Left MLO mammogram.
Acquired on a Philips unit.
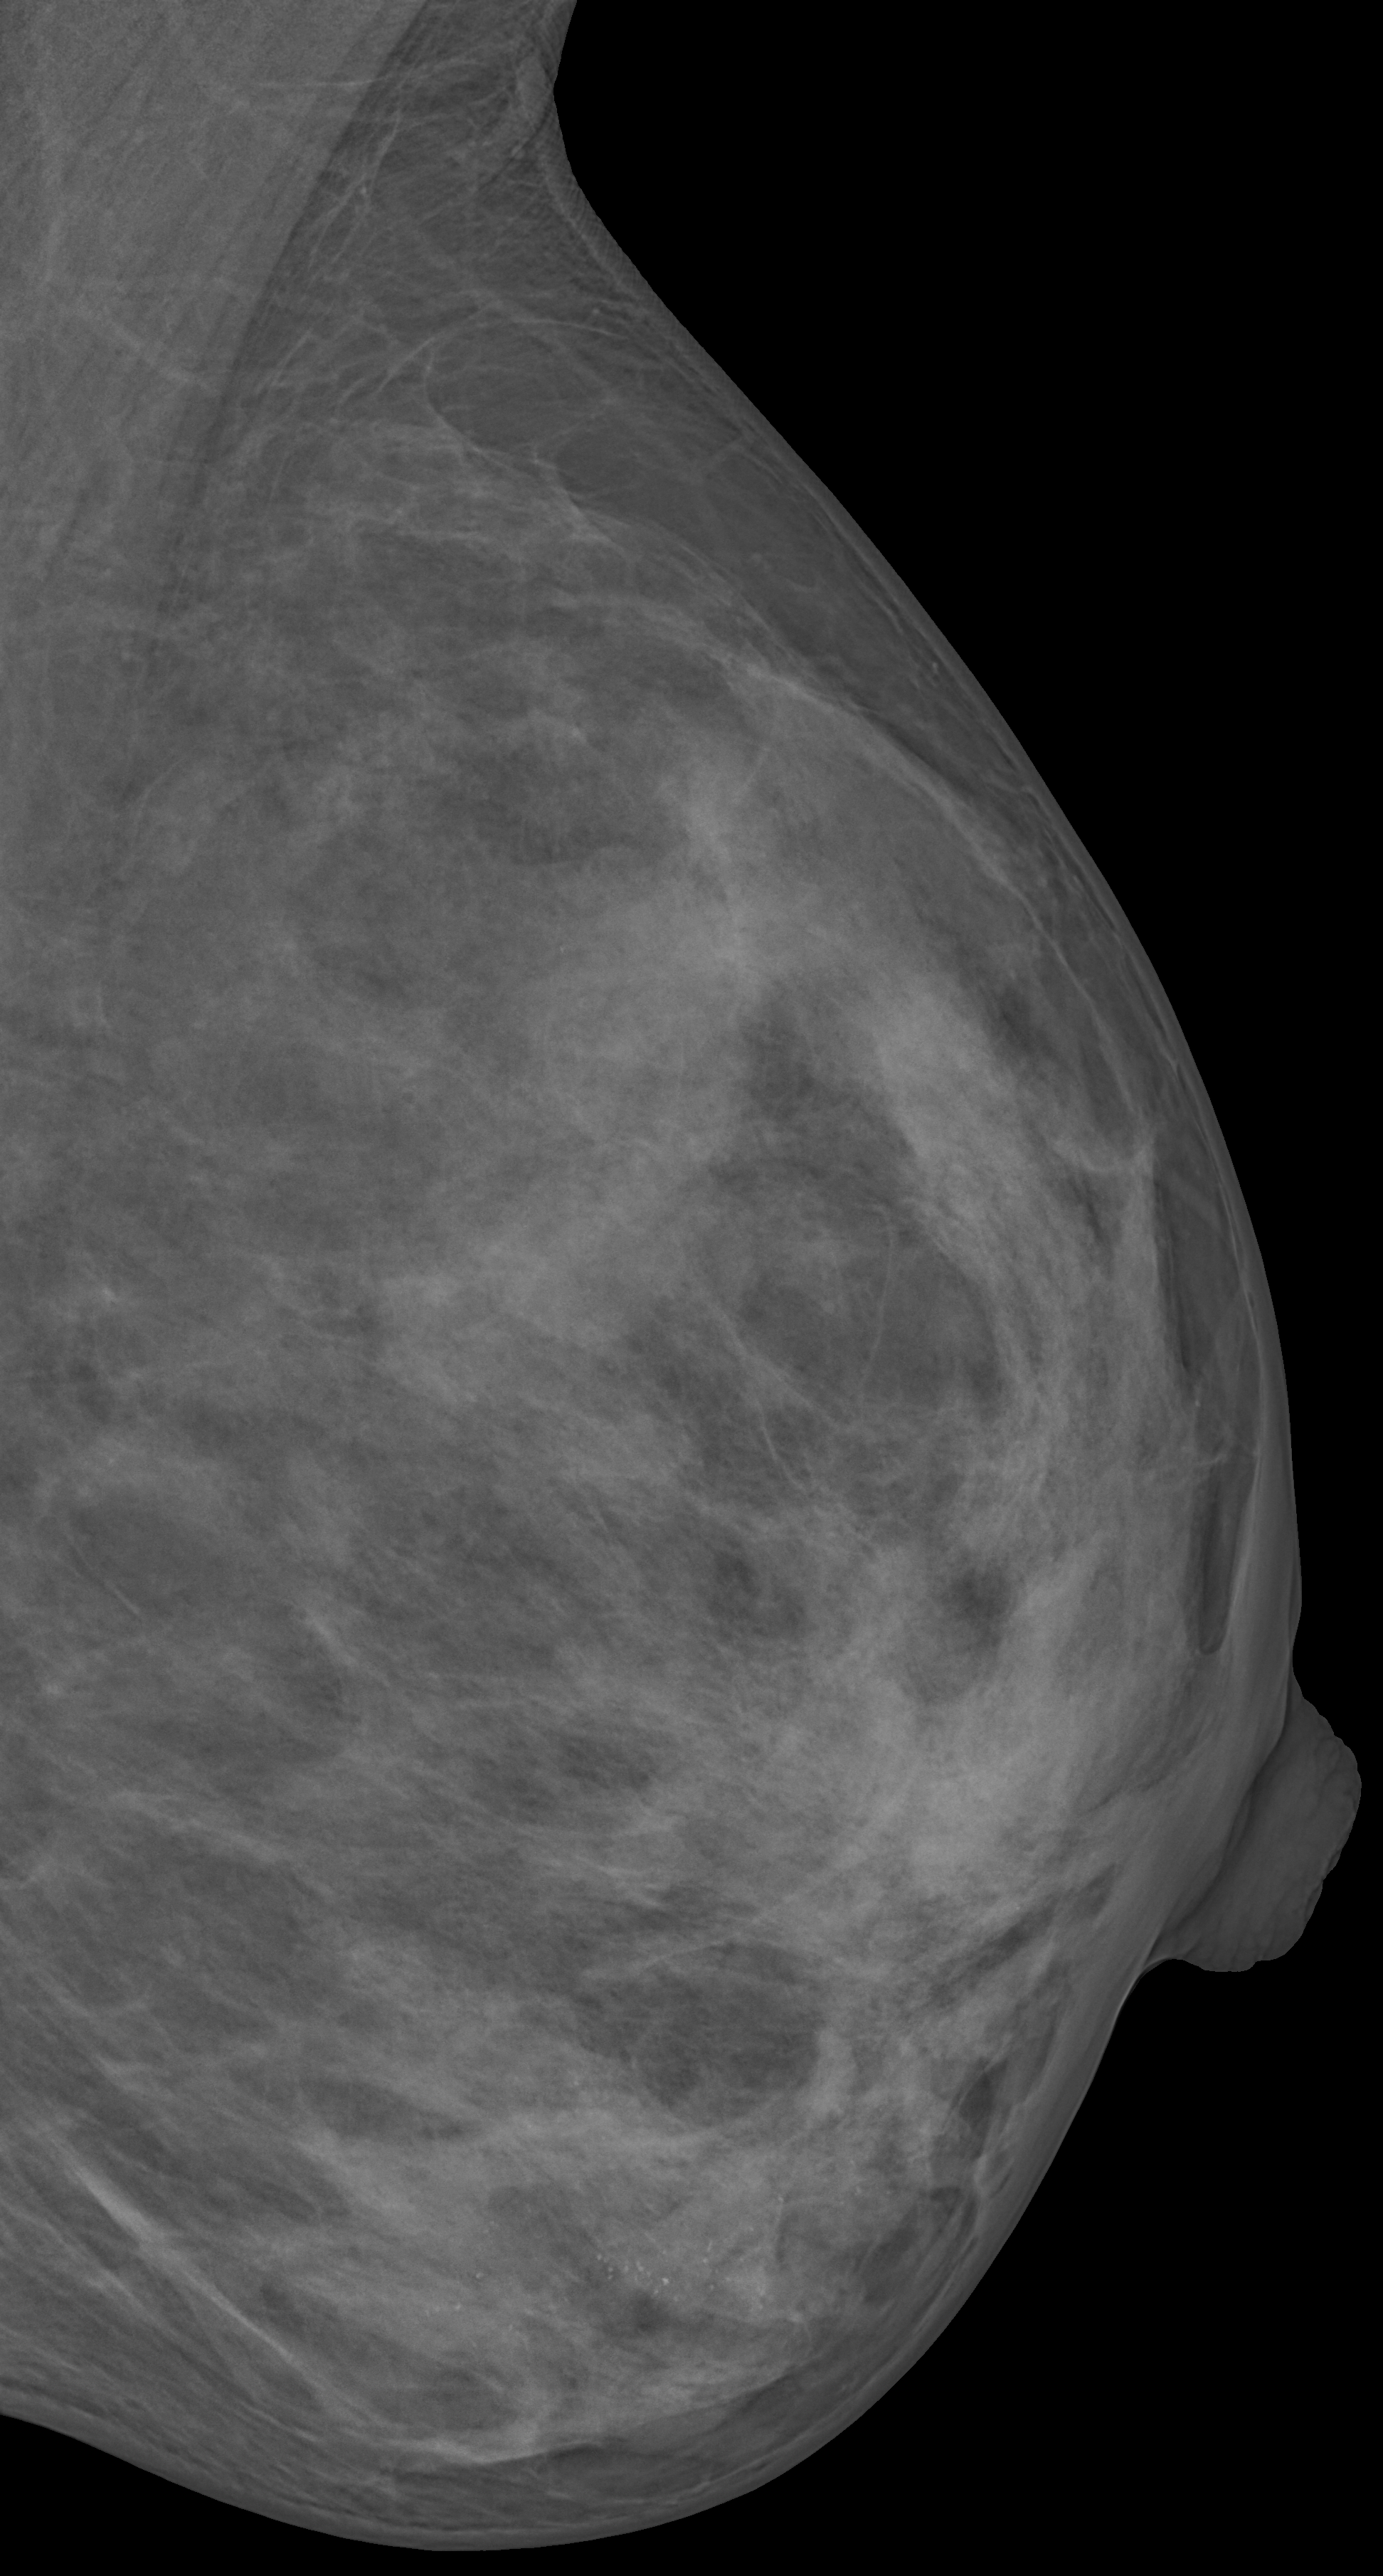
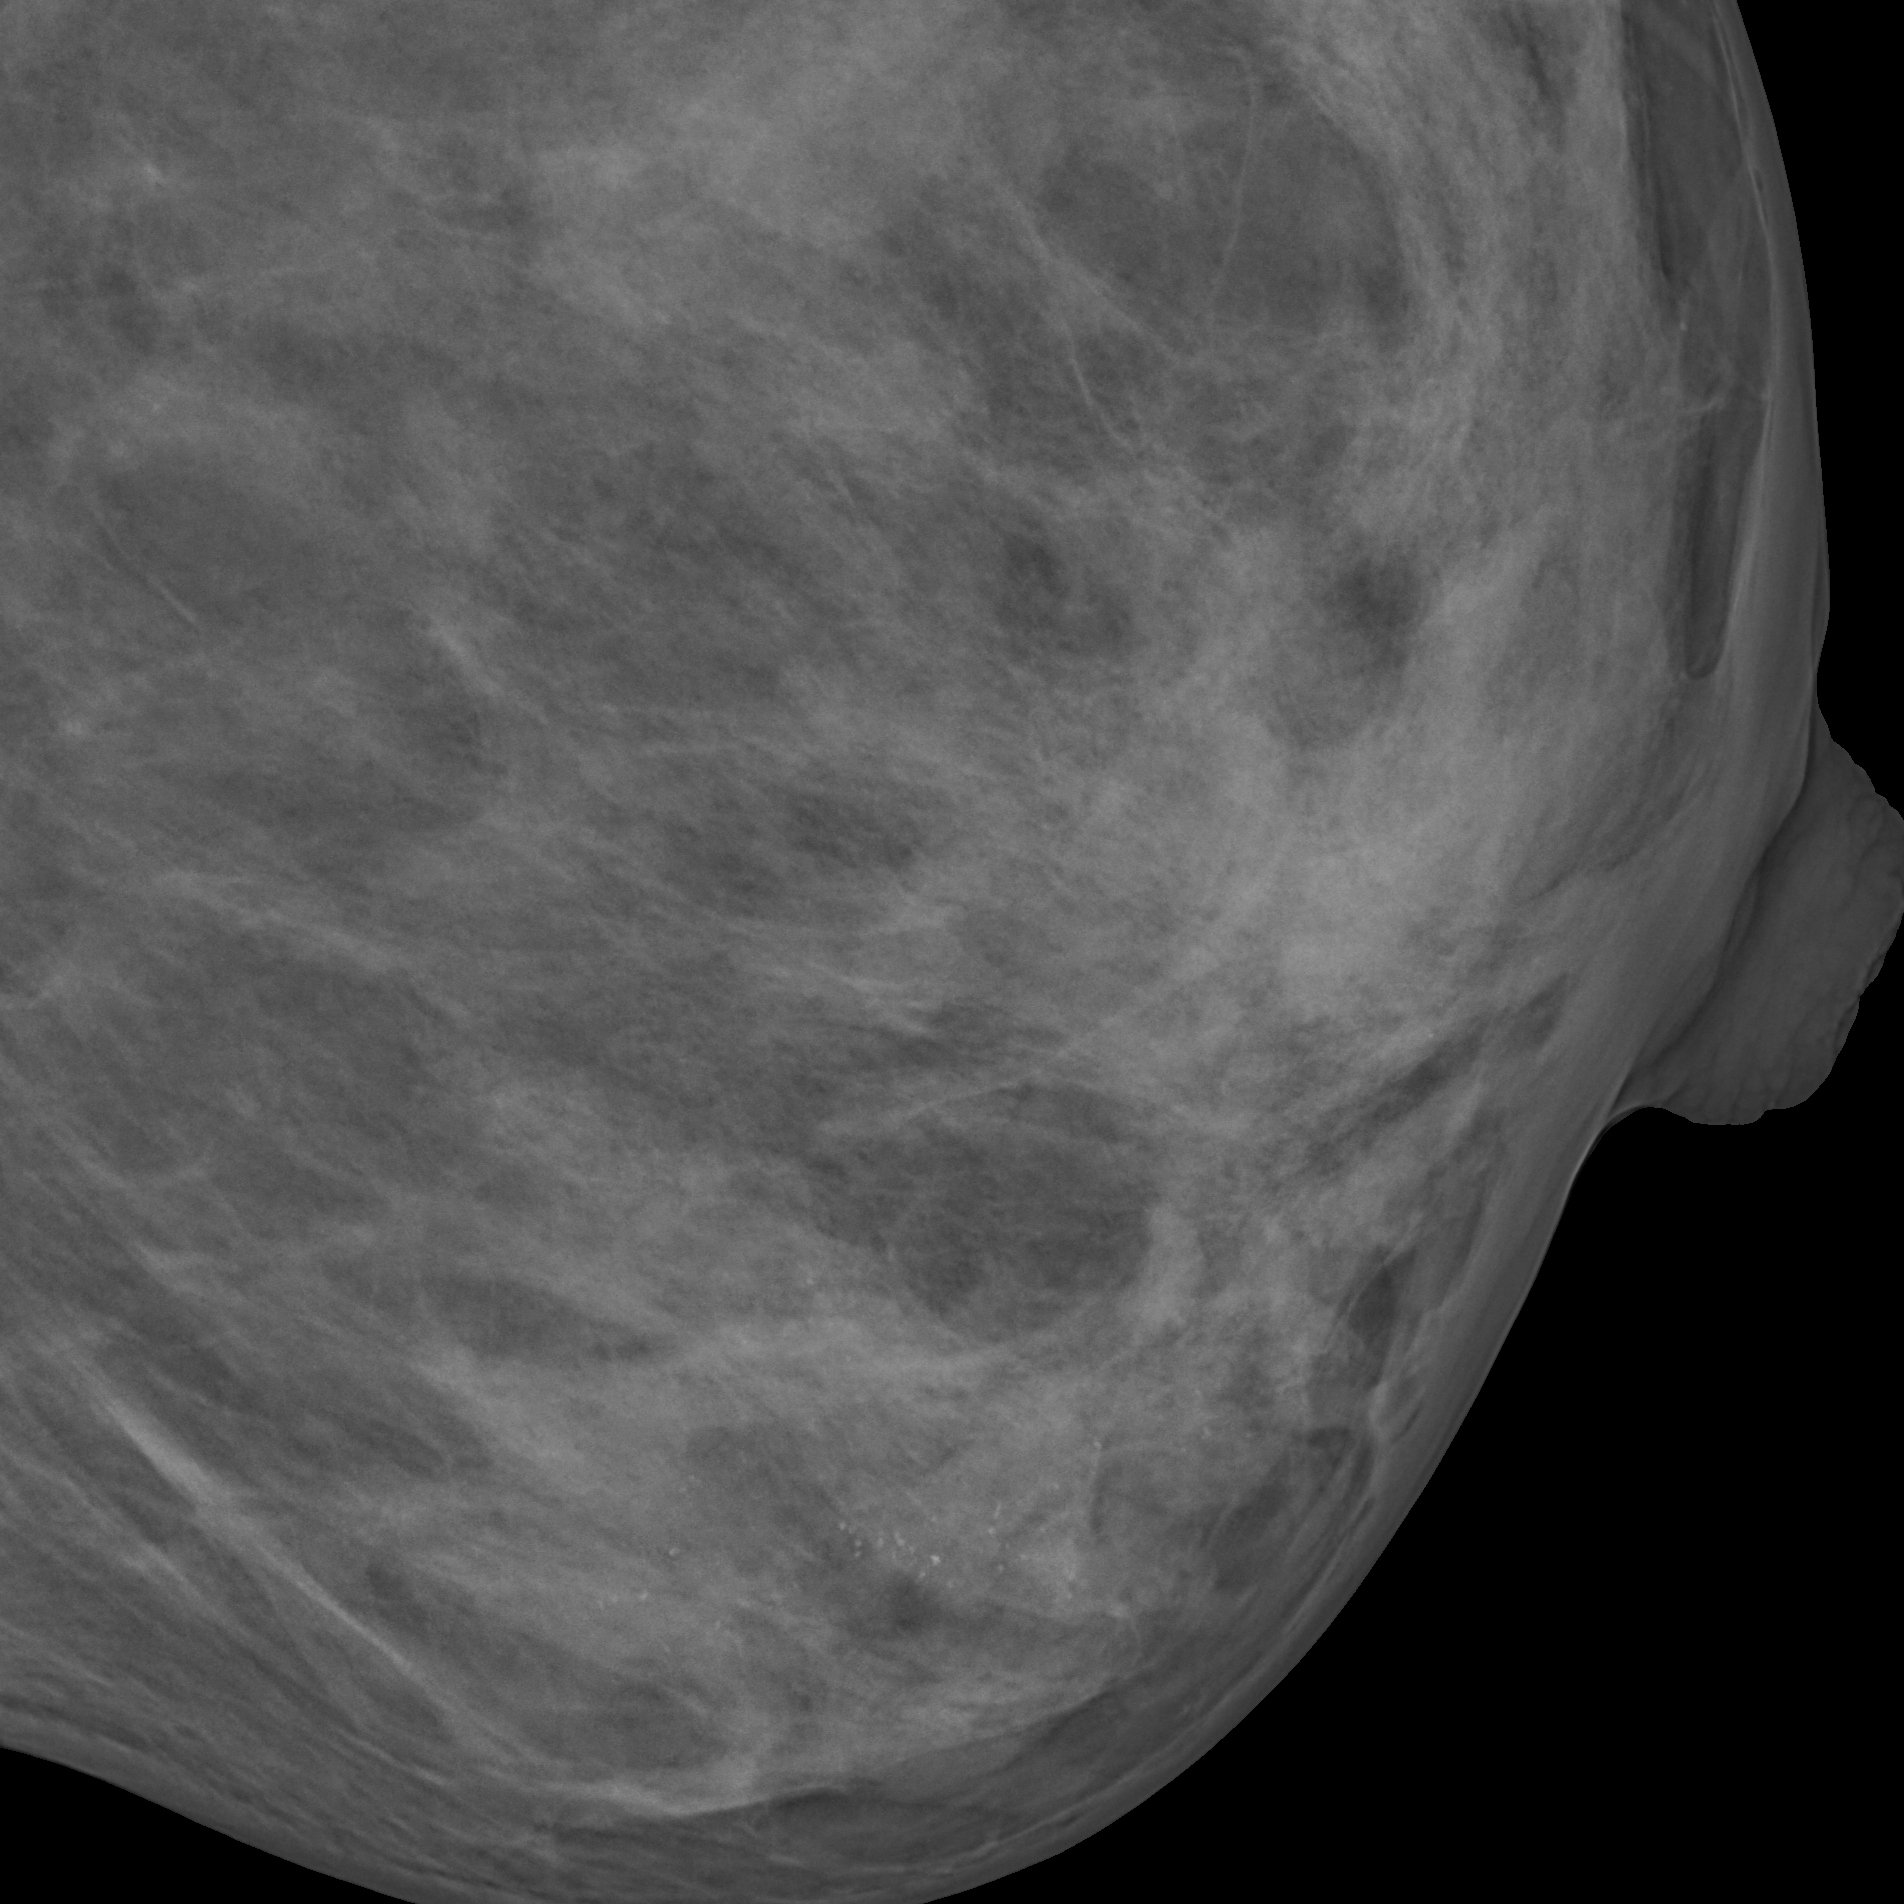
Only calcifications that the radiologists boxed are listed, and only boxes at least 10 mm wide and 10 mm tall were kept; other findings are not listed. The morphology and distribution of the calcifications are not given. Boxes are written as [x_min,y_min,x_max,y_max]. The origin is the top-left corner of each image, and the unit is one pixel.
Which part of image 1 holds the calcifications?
In image 1, one box marks microcalcifications, at [294,2137,852,2376].
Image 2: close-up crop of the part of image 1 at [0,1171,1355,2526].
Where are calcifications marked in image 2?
In image 2, the box around the marked calcifications lies at [413,1357,1198,1693].